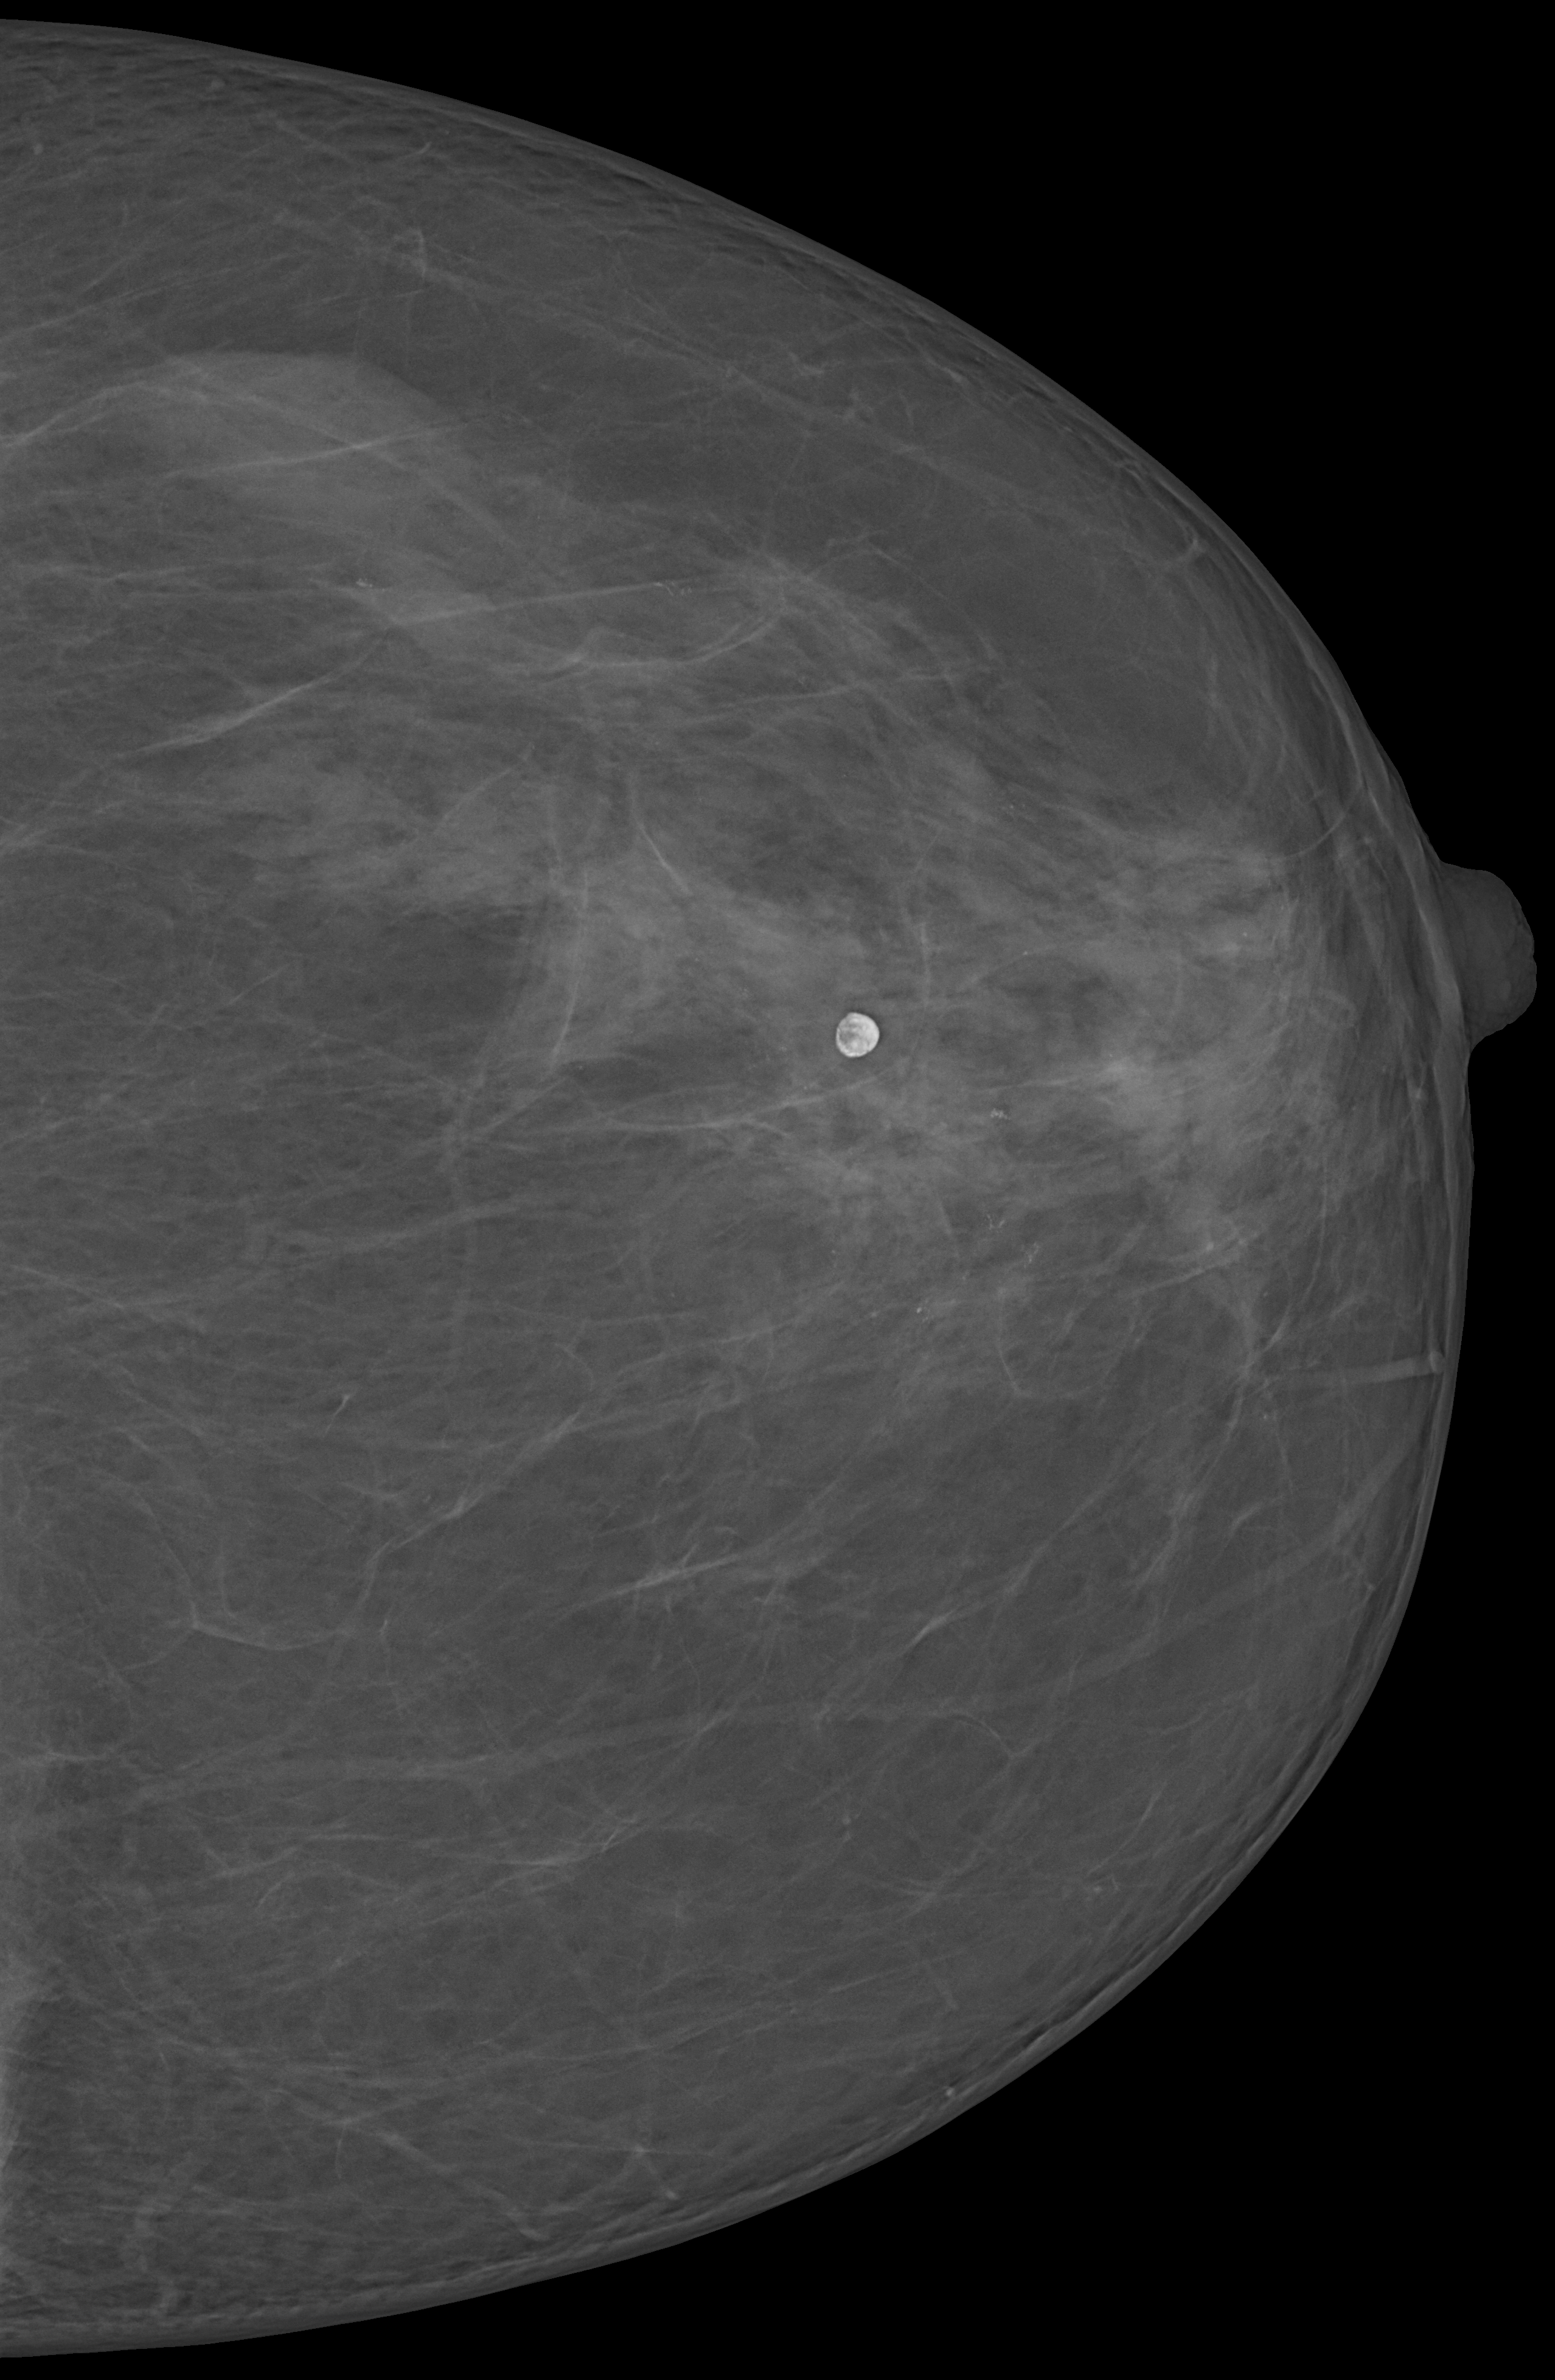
Craniocaudal view, left breast, digital mammogram.
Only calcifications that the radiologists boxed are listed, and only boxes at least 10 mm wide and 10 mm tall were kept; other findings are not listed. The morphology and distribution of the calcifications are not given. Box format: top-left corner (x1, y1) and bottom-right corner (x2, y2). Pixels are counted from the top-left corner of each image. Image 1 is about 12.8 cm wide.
In image 1, one box marks calcifications, at {"x1": 770, "y1": 1110, "x2": 1160, "y2": 1321}.
The box measures about 32 x 17 mm (width x height).
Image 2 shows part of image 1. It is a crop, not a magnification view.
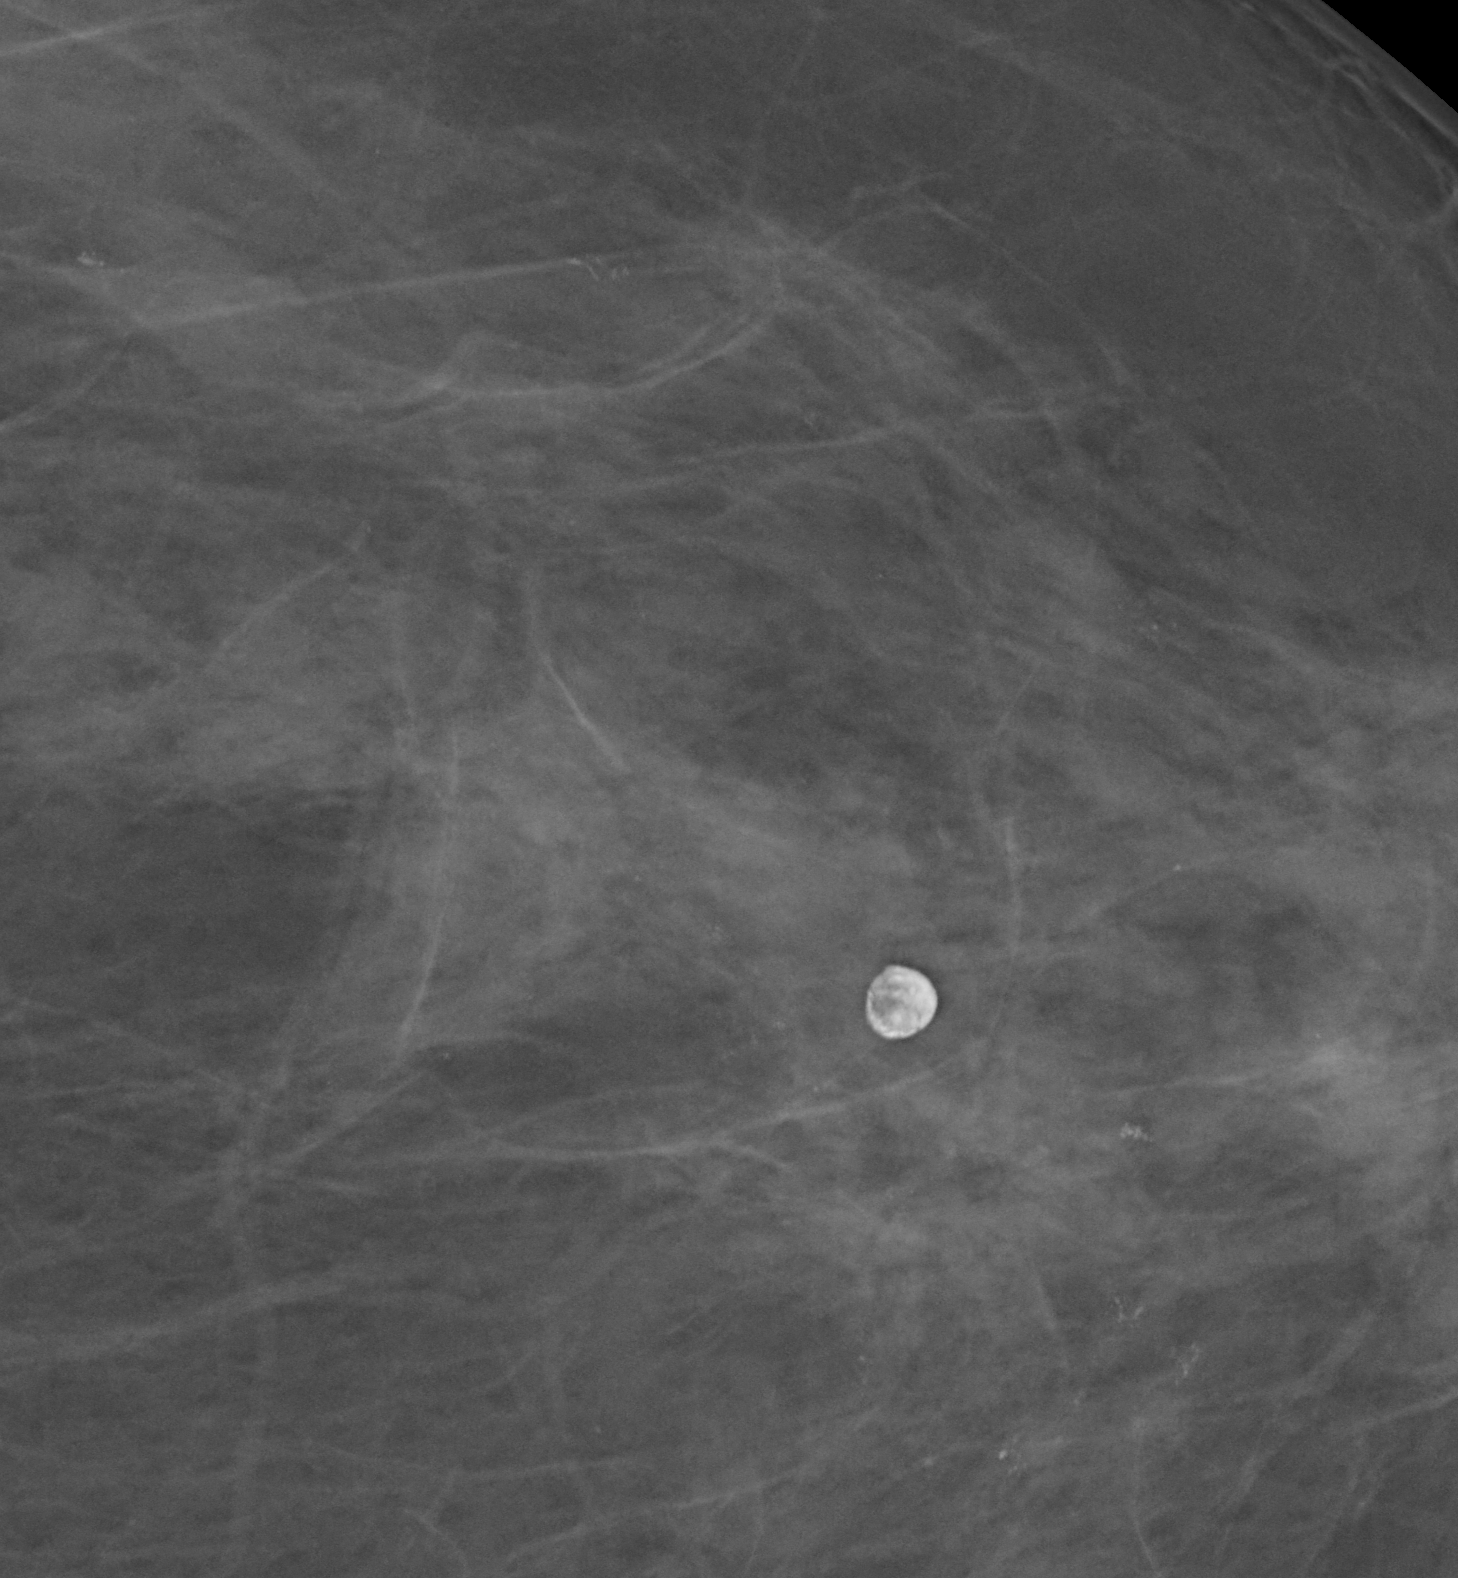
In image 2, the box around the marked calcifications lies at {"x1": 757, "y1": 1126, "x2": 1398, "y2": 1472}.